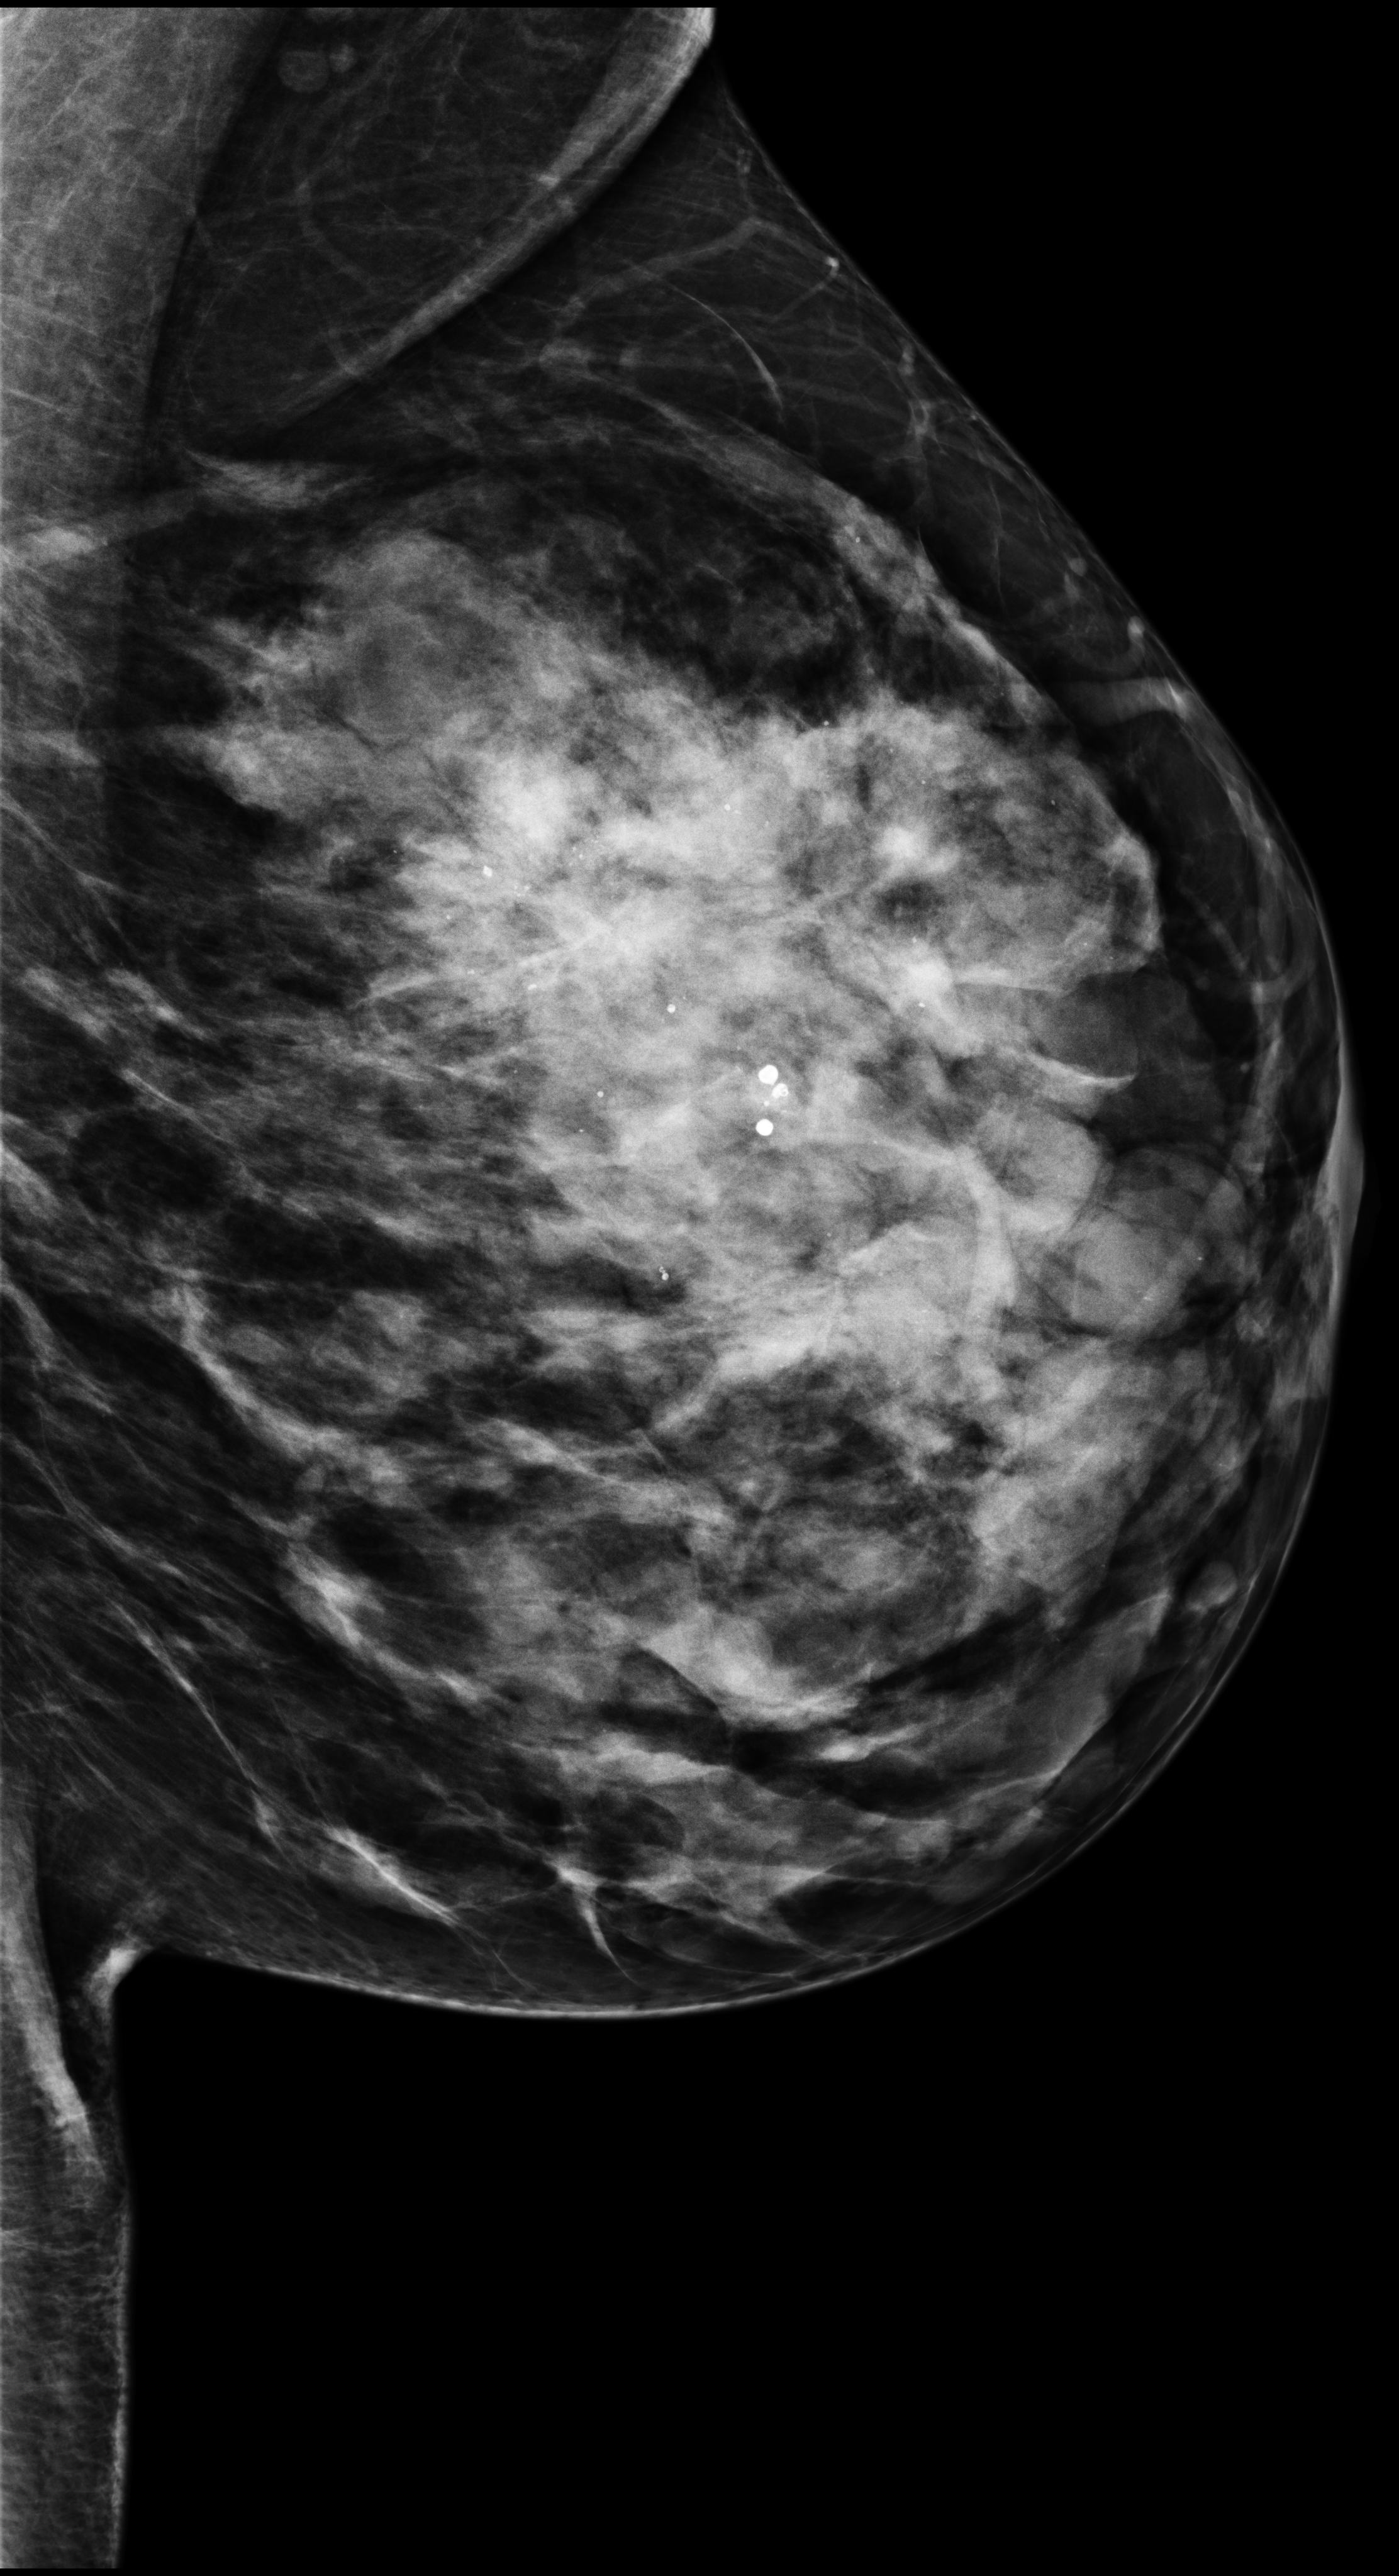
Left MLO mammogram.
The image comes from a Hologic system.
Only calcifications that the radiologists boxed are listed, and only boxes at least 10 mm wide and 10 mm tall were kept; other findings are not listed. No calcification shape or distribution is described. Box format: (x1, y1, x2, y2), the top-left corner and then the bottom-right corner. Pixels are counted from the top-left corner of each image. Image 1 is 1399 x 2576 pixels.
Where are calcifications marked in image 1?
In image 1, two boxes mark microcalcifications, at (434, 794, 658, 969) and (454, 818, 634, 937).
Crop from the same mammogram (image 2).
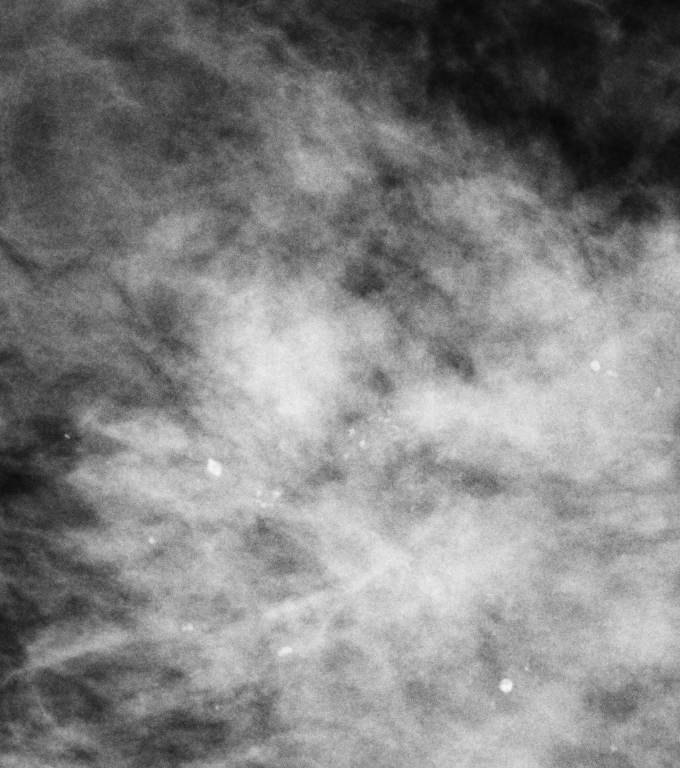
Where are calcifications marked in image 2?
Marked in image 2: microcalcifications, at (129, 344, 485, 623) and (160, 383, 447, 572).